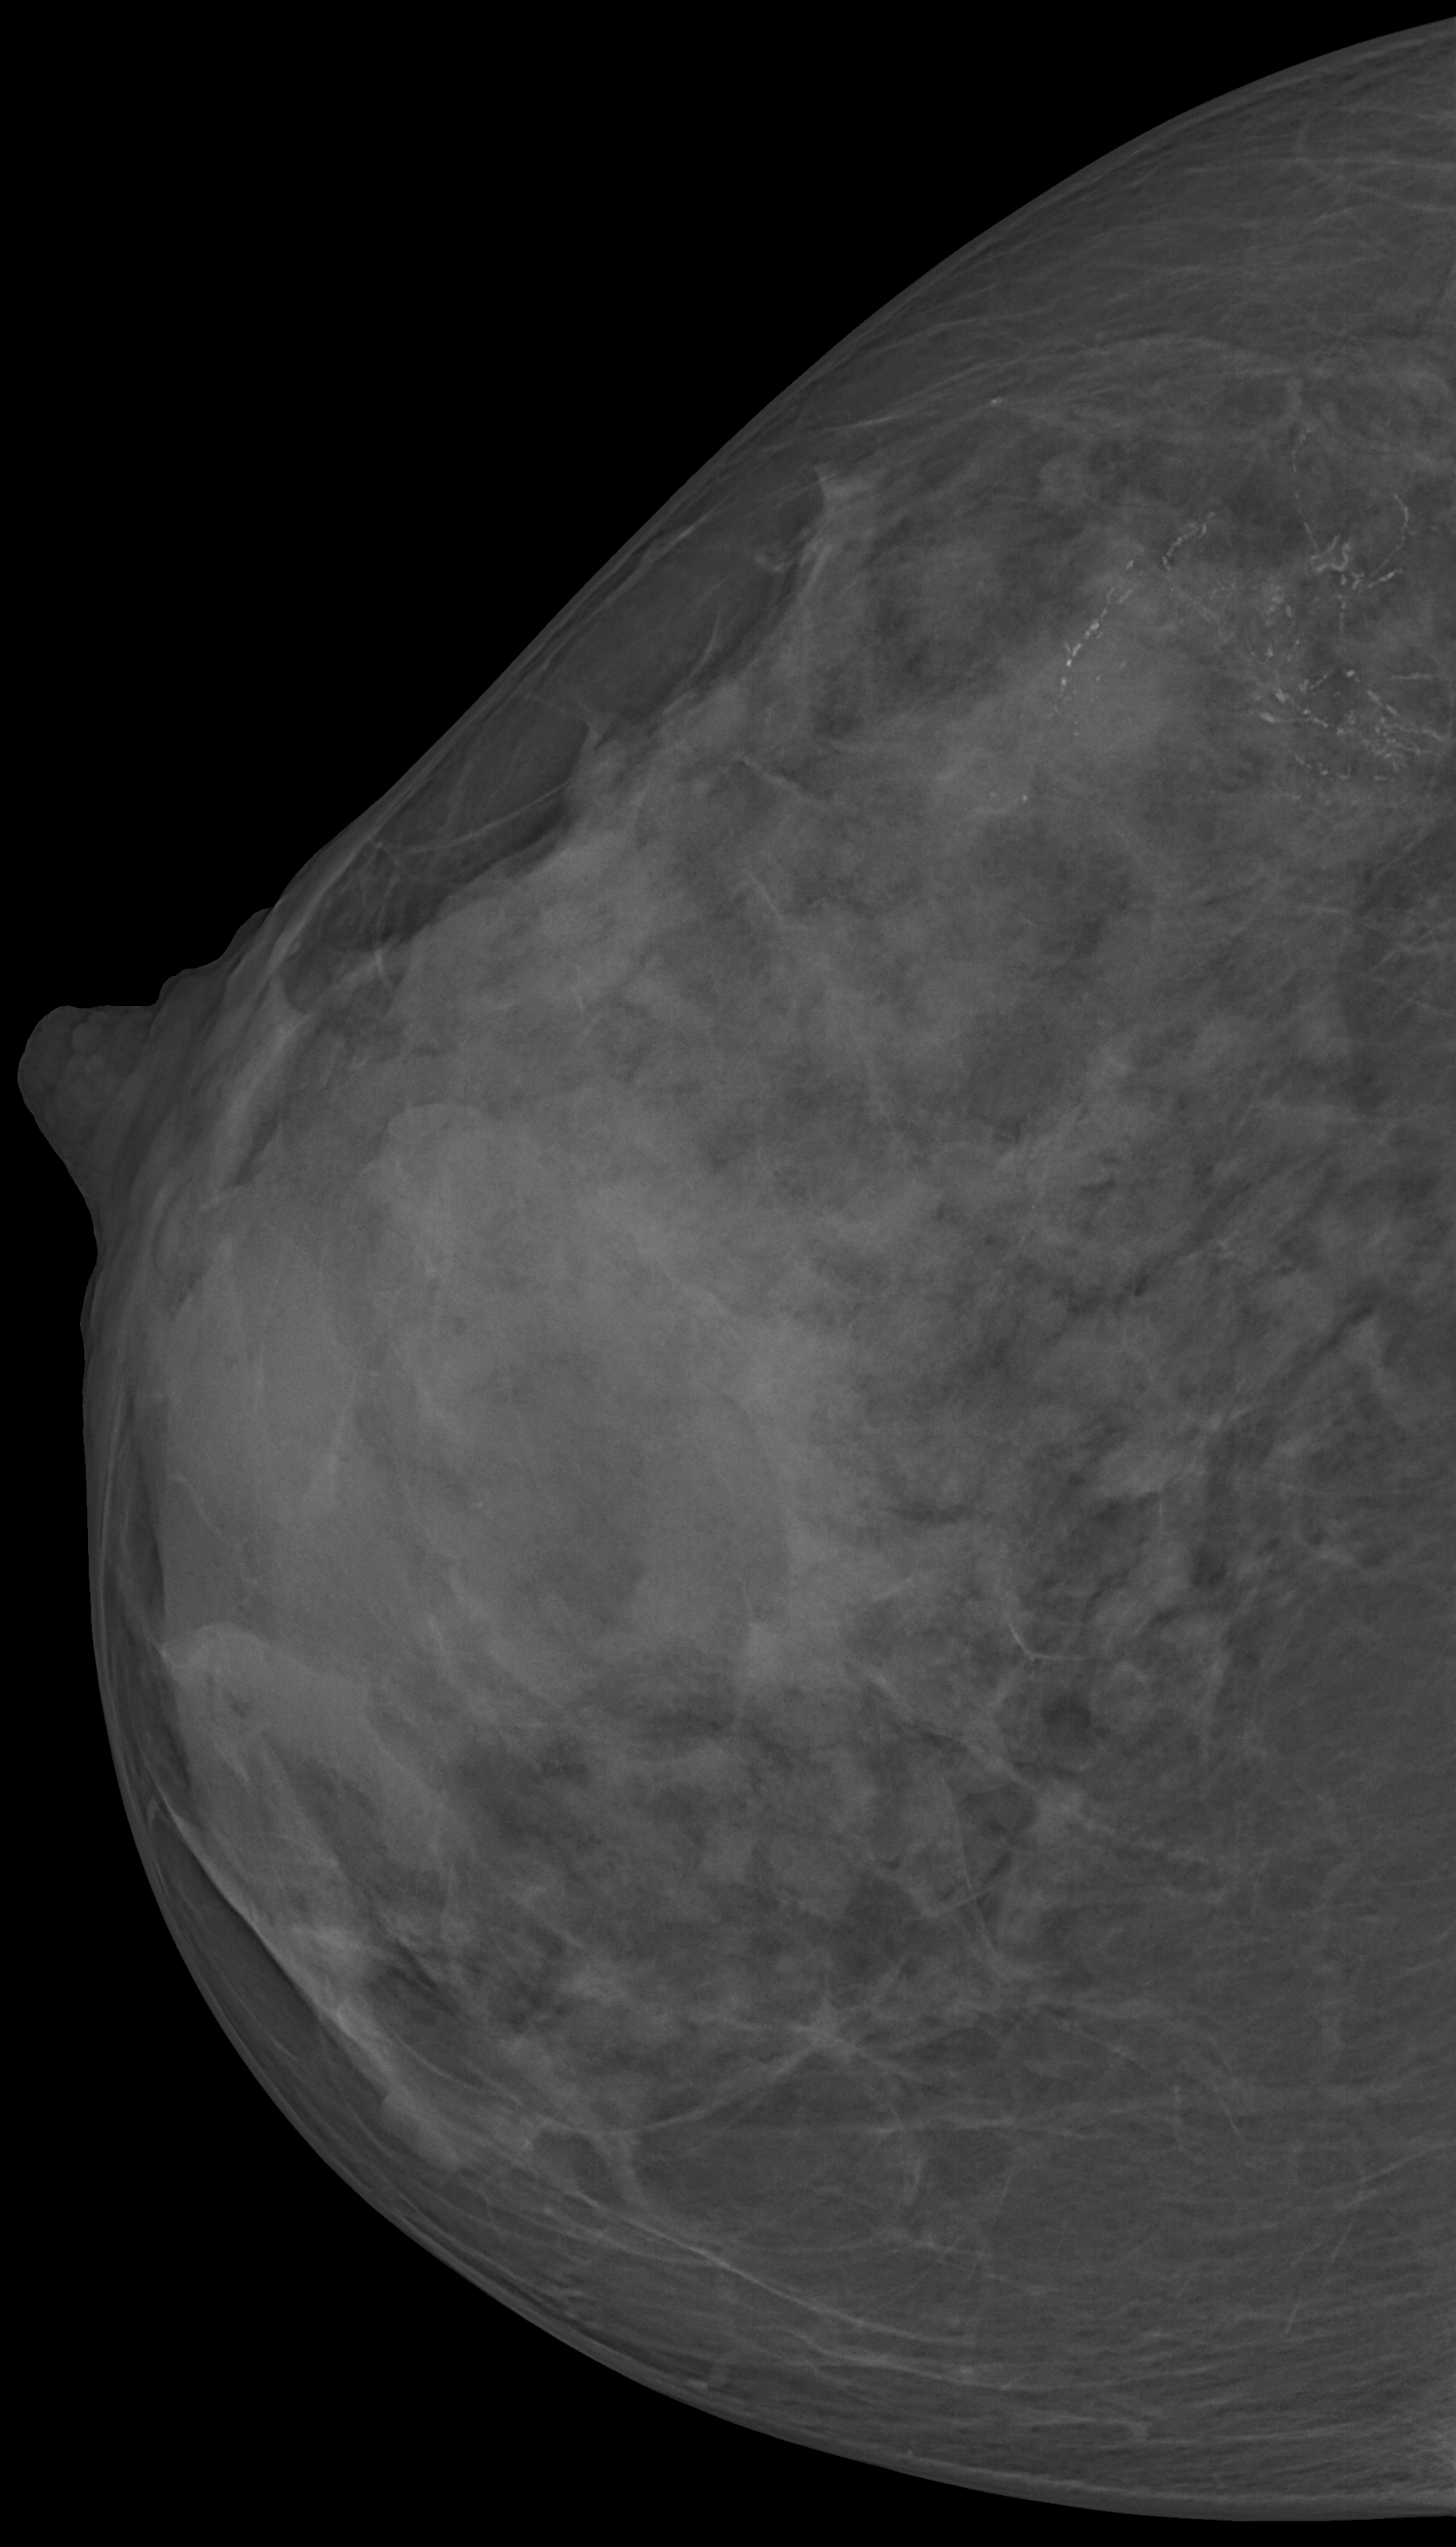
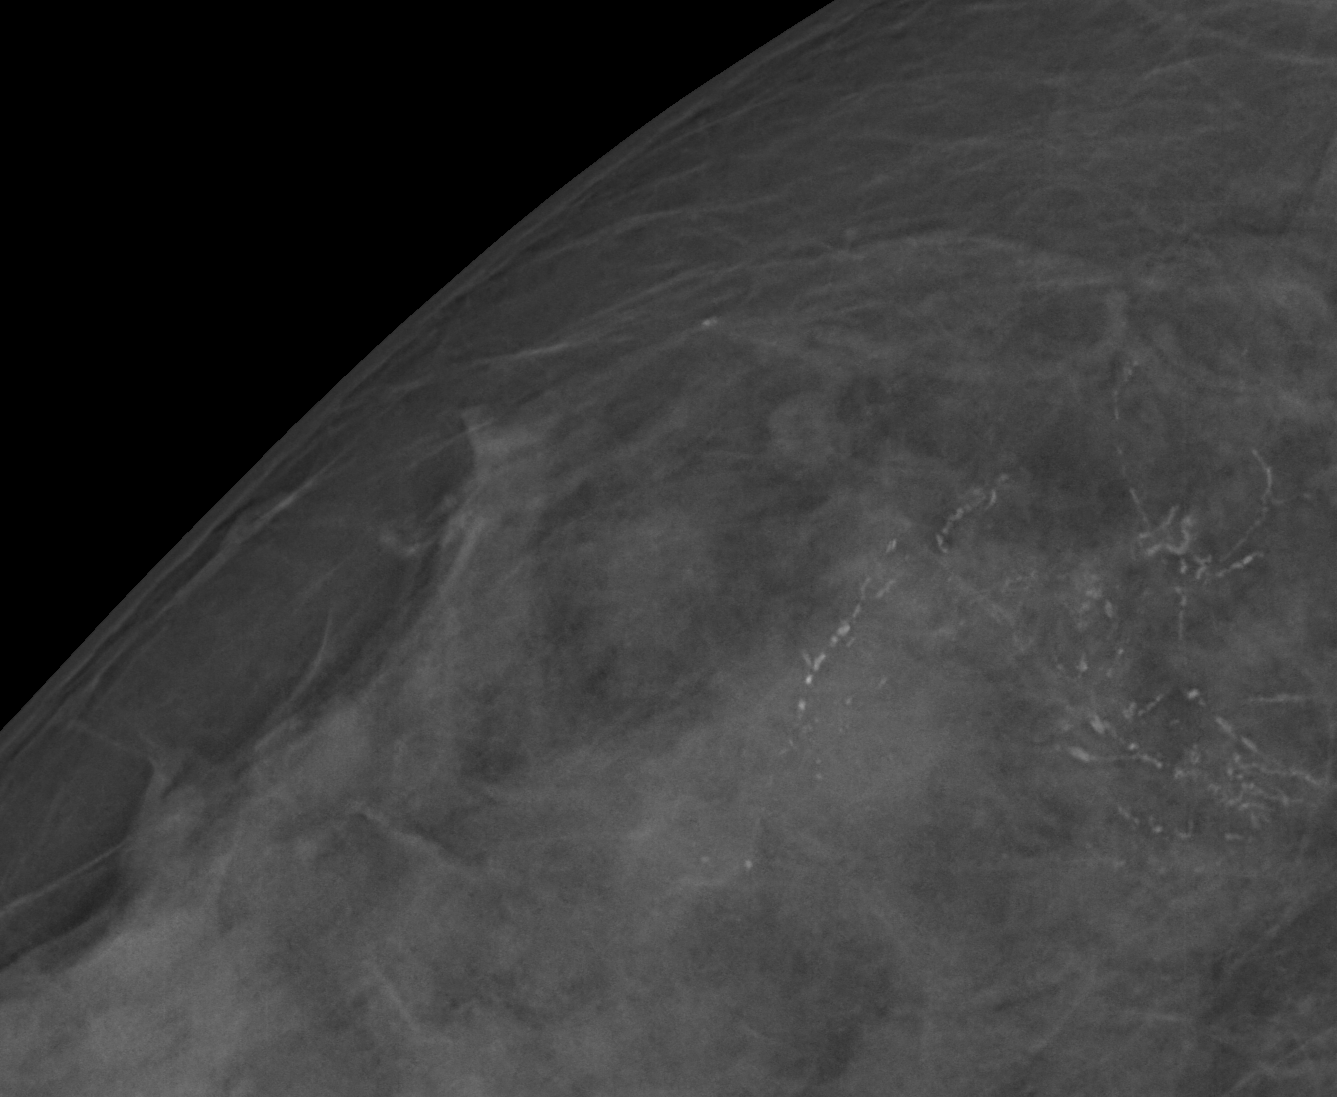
This is the CC view of the right breast.
Acquired on a Philips unit.
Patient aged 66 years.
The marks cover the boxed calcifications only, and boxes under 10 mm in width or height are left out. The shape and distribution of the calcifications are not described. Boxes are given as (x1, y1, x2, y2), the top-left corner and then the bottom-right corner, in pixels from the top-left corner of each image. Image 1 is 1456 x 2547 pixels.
Marked calcifications in image 1: (1000, 455, 1389, 832); (1210, 413, 1456, 796)
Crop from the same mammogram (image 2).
Marked calcifications in image 2: (715, 396, 1246, 910); (1001, 338, 1337, 862)